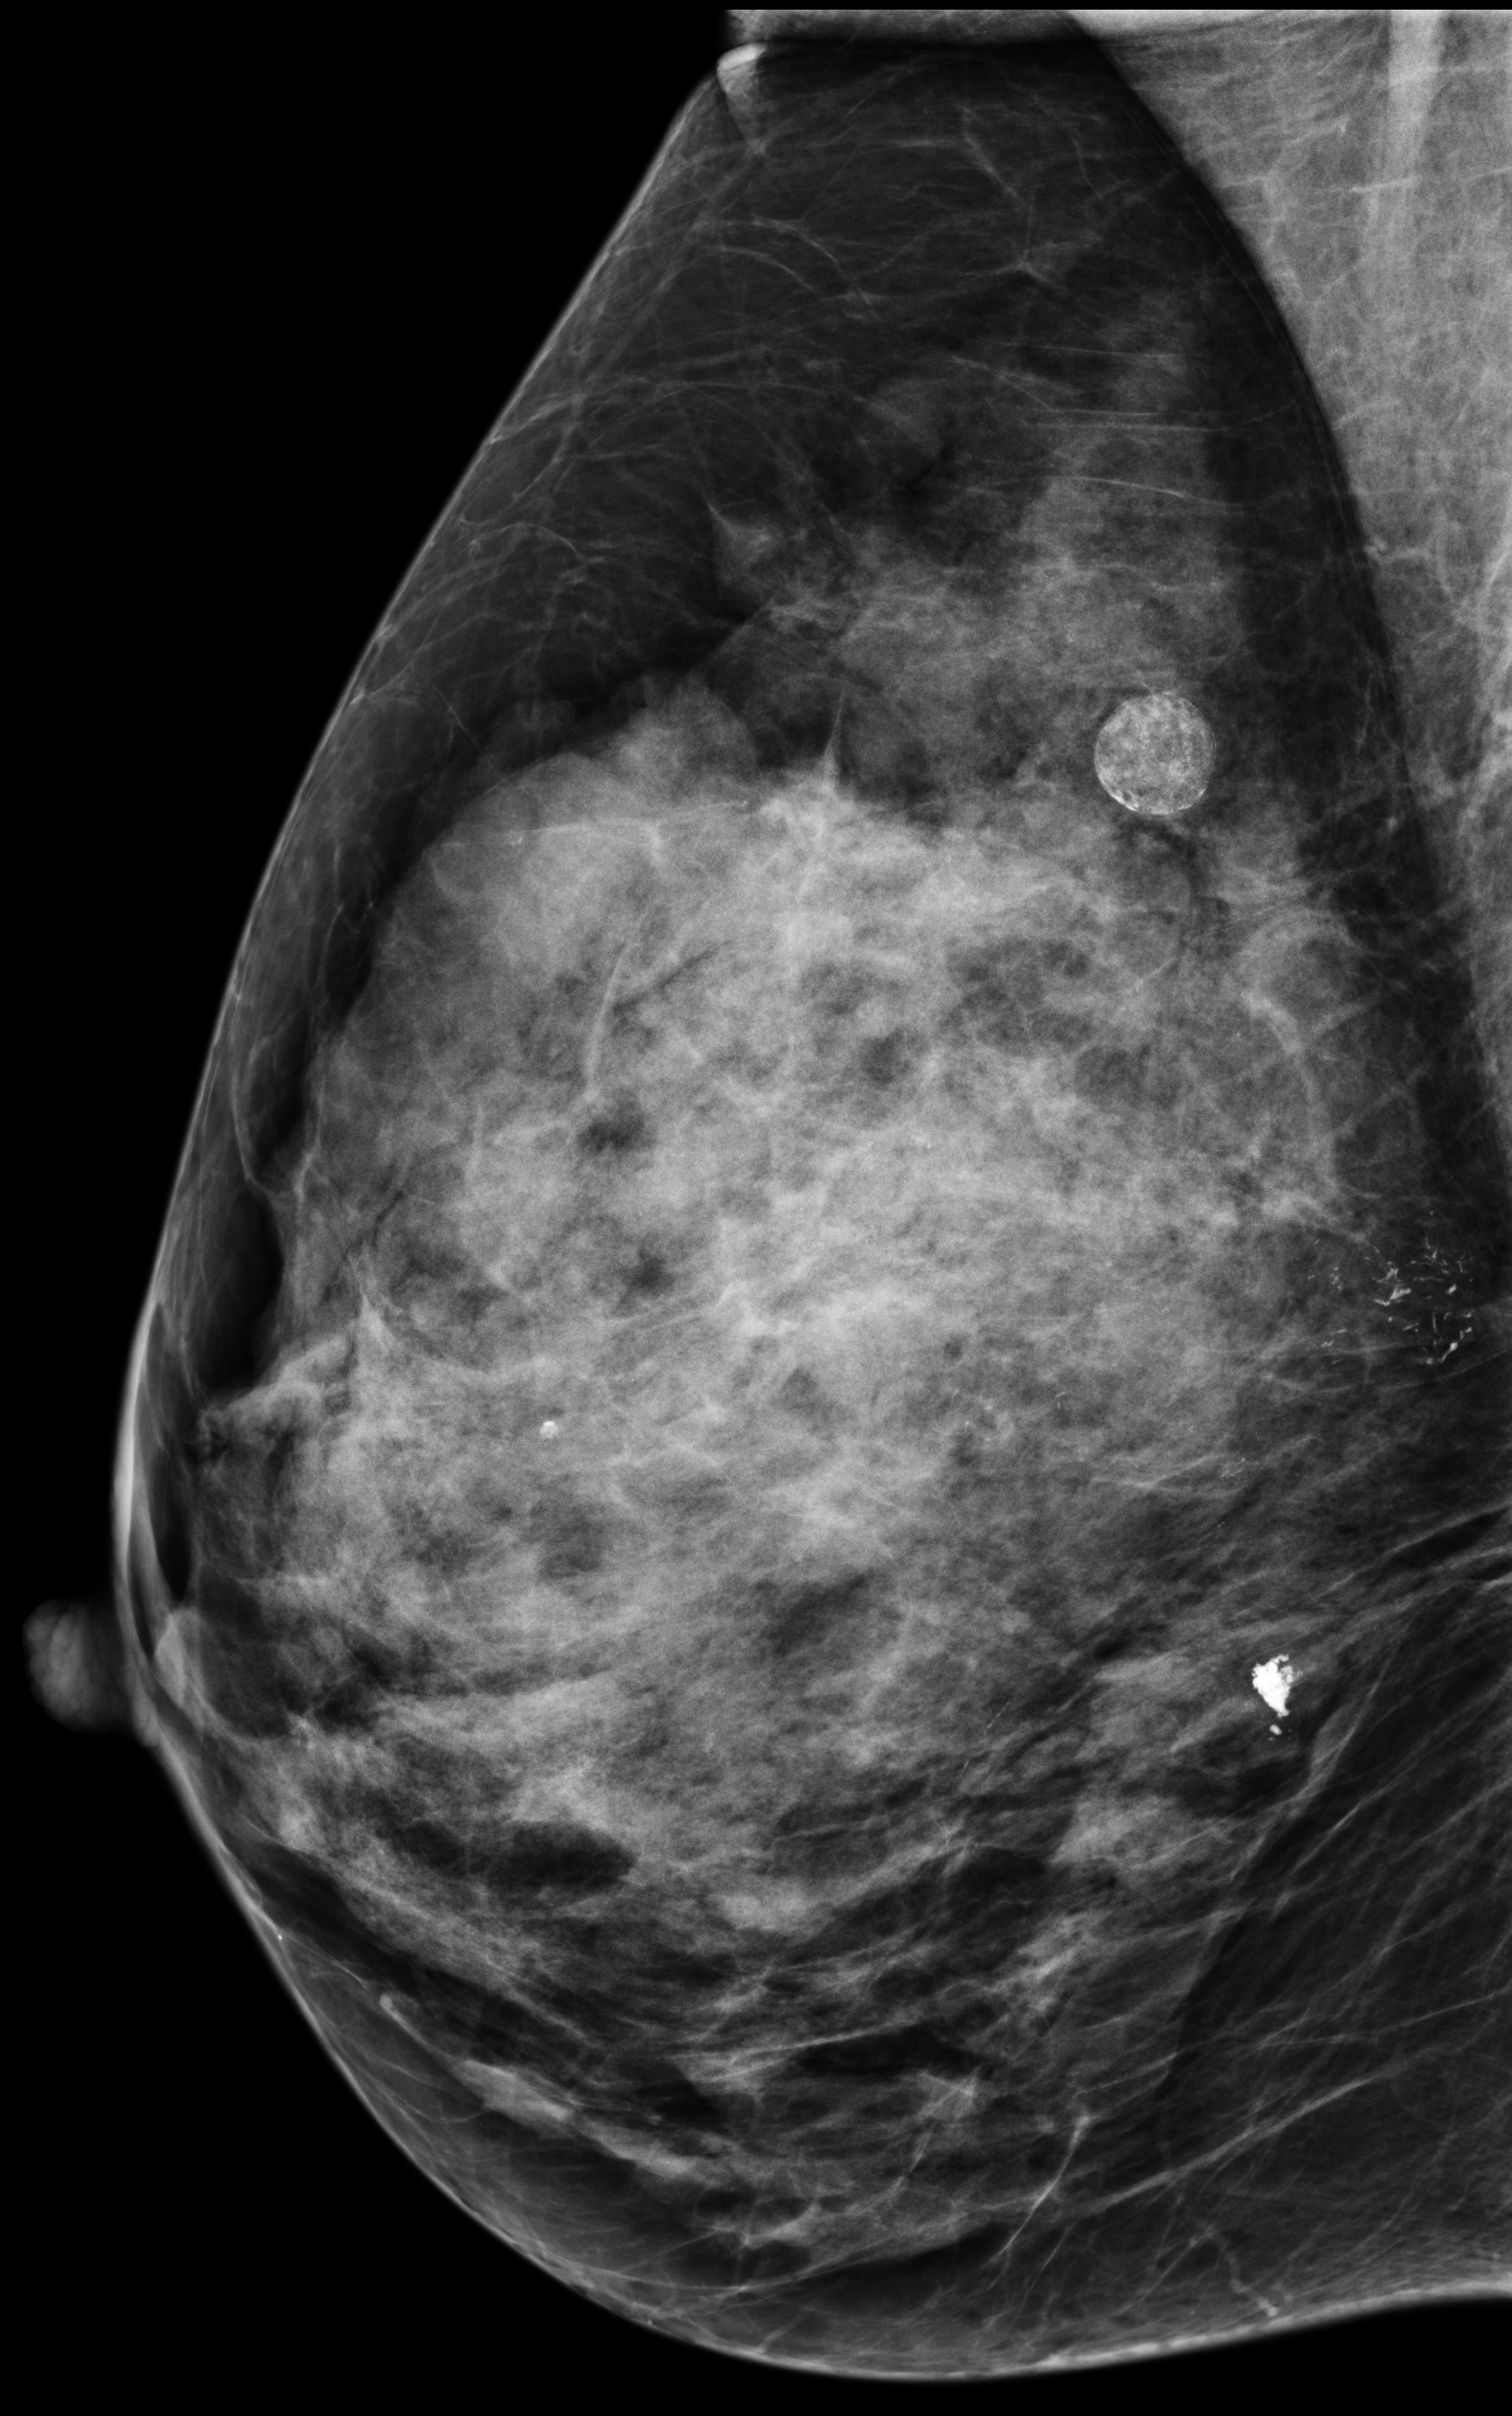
This is the MLO view of the right breast.
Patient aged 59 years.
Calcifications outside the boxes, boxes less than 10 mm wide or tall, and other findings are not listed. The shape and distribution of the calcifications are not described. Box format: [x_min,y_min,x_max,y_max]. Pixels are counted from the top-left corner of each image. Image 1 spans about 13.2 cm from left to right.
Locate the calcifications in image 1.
In image 1, two boxes mark calcifications, at [927,1350,1090,1473] and [1280,1206,1500,1398].
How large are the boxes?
Size of the boxes: about 14 x 11 mm and 19 x 17 mm (width x height).
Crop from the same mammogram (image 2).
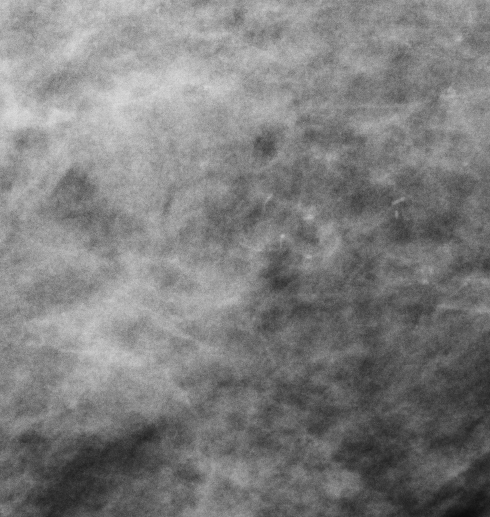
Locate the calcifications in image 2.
Calcifications are marked in image 2 (one box): [233,146,435,298].
Image 2 contains the first of the boxes listed for image 1.
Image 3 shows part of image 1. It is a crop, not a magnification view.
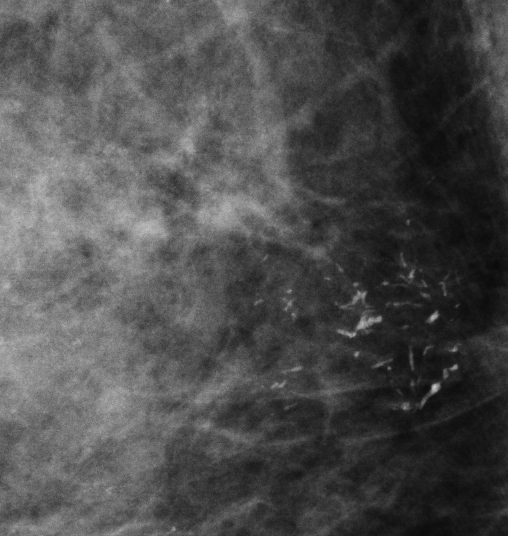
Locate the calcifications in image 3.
Within this crop (image 3) the box around the marked calcifications lies at [219,214,493,452].
Image 3 contains the second of the boxes listed for image 1.